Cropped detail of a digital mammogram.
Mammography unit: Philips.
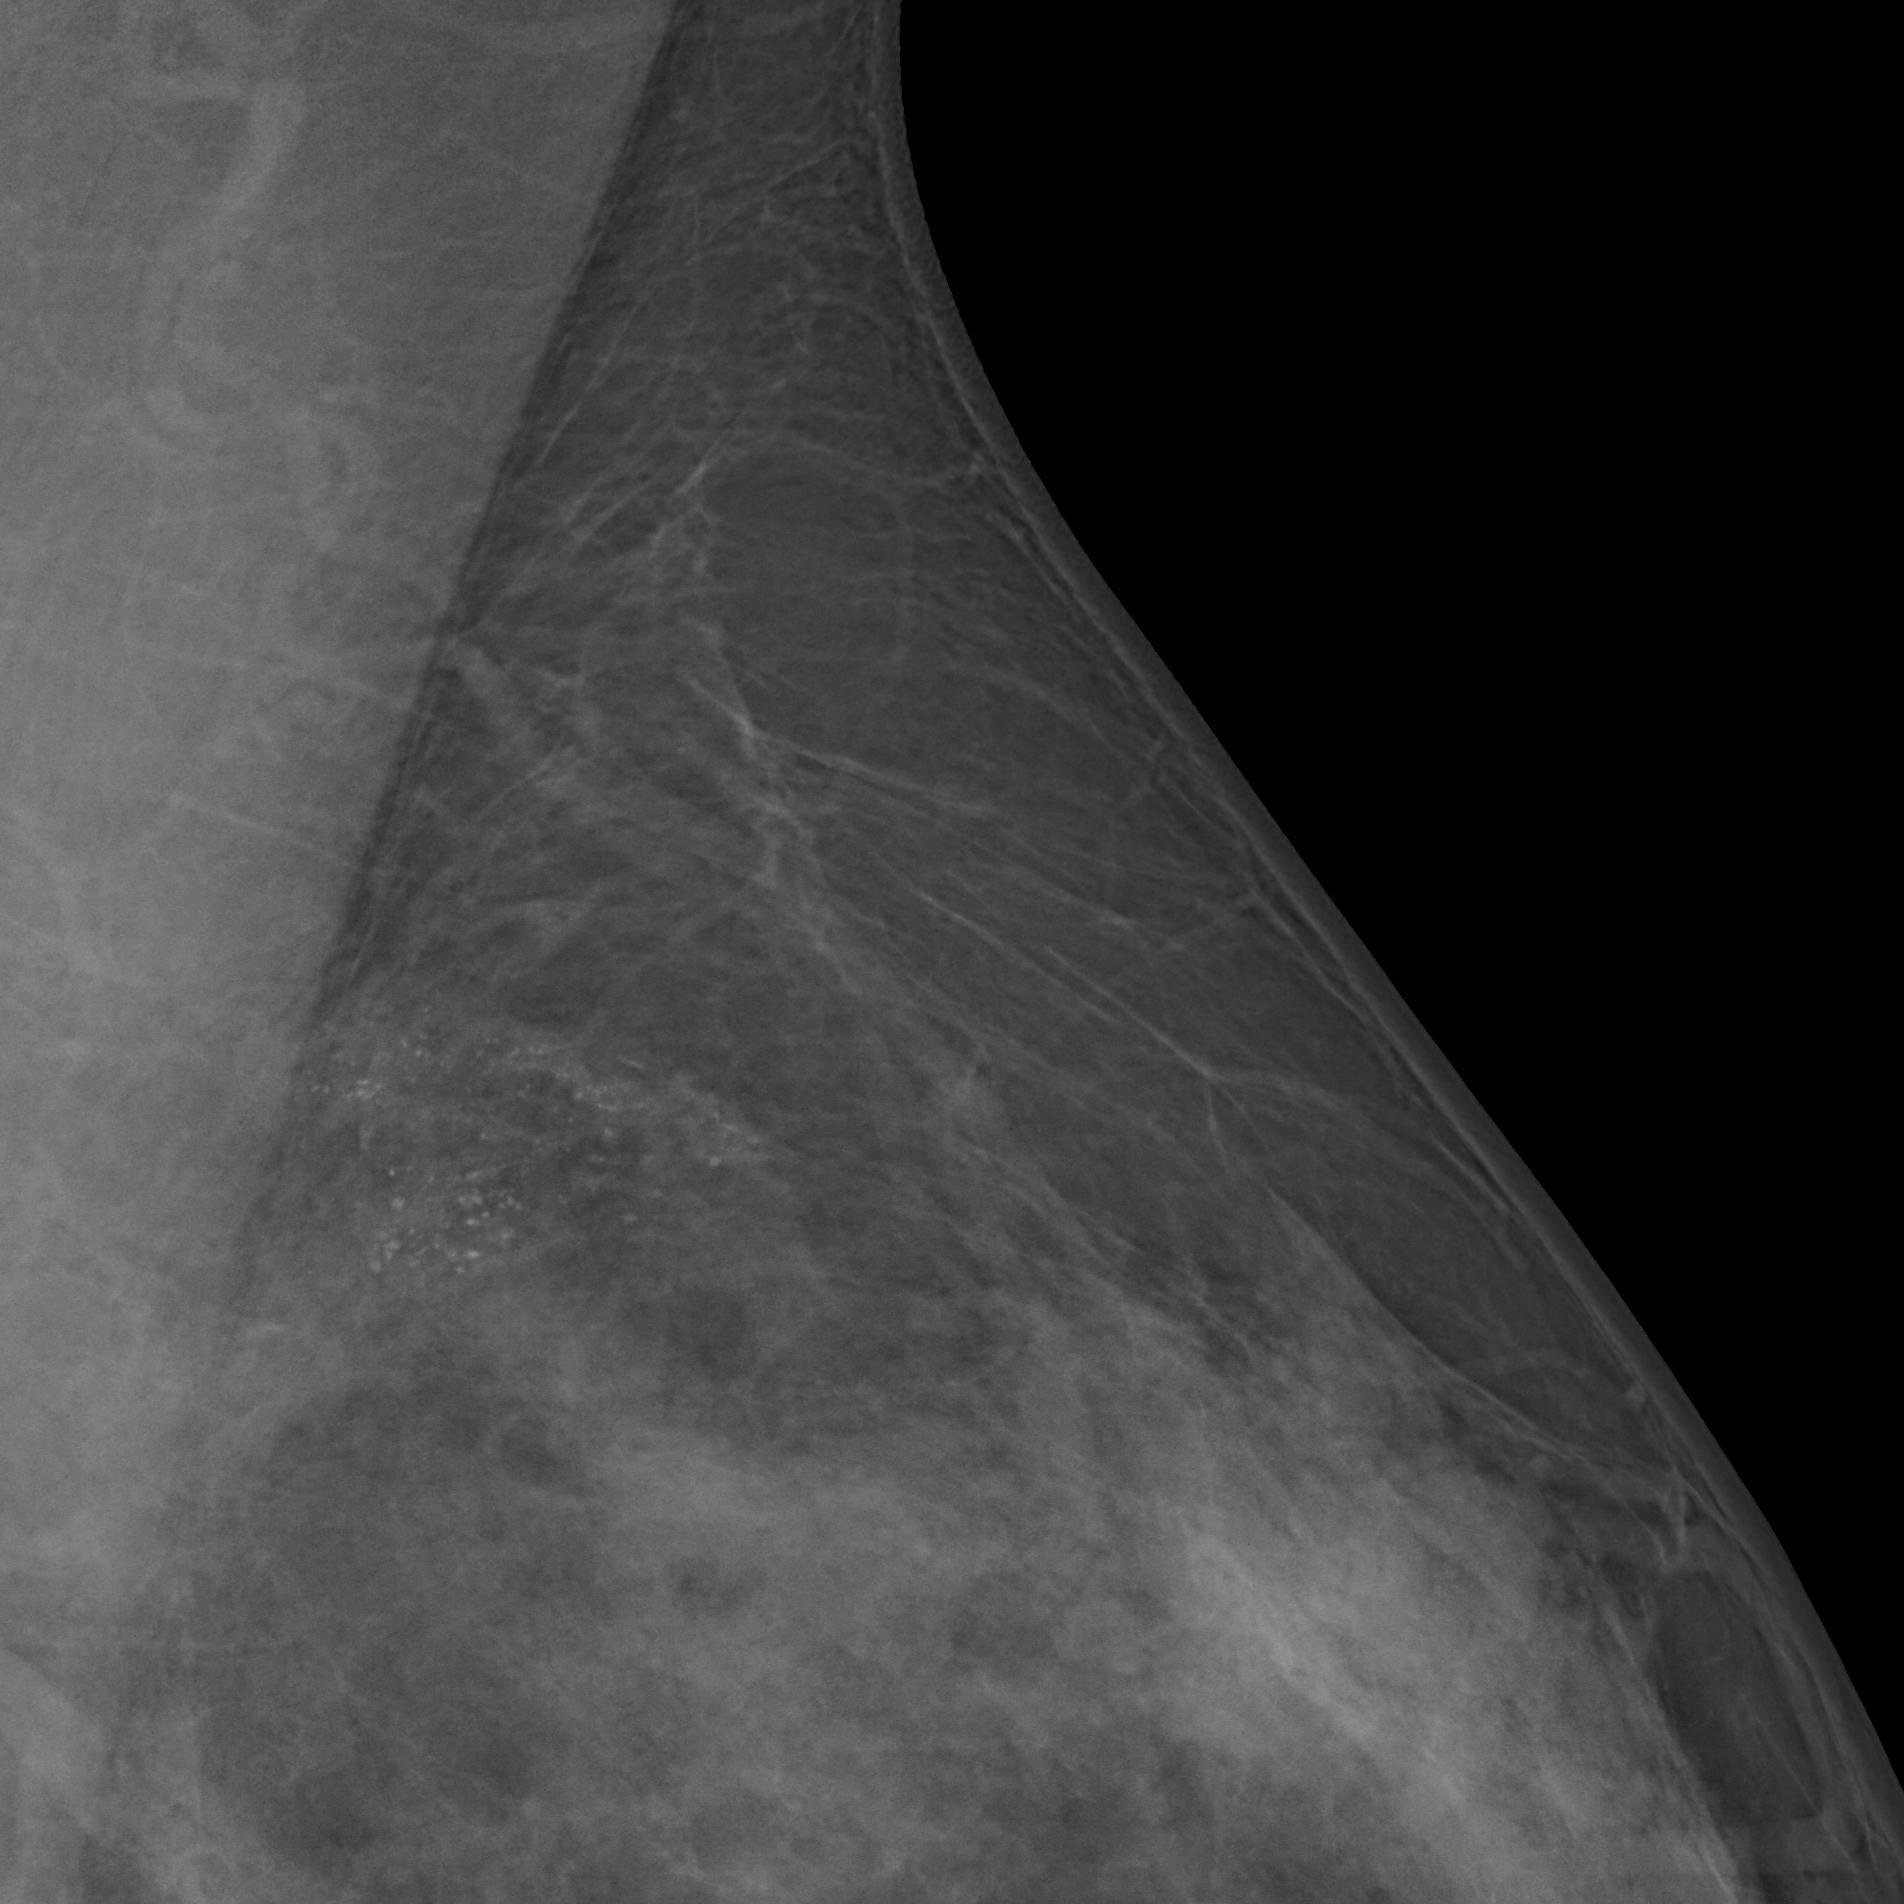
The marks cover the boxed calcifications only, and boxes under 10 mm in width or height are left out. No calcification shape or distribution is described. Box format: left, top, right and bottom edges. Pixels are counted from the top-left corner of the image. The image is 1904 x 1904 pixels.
Microcalcifications are marked (one box): {"left": 237, "top": 983, "right": 789, "bottom": 1307}.